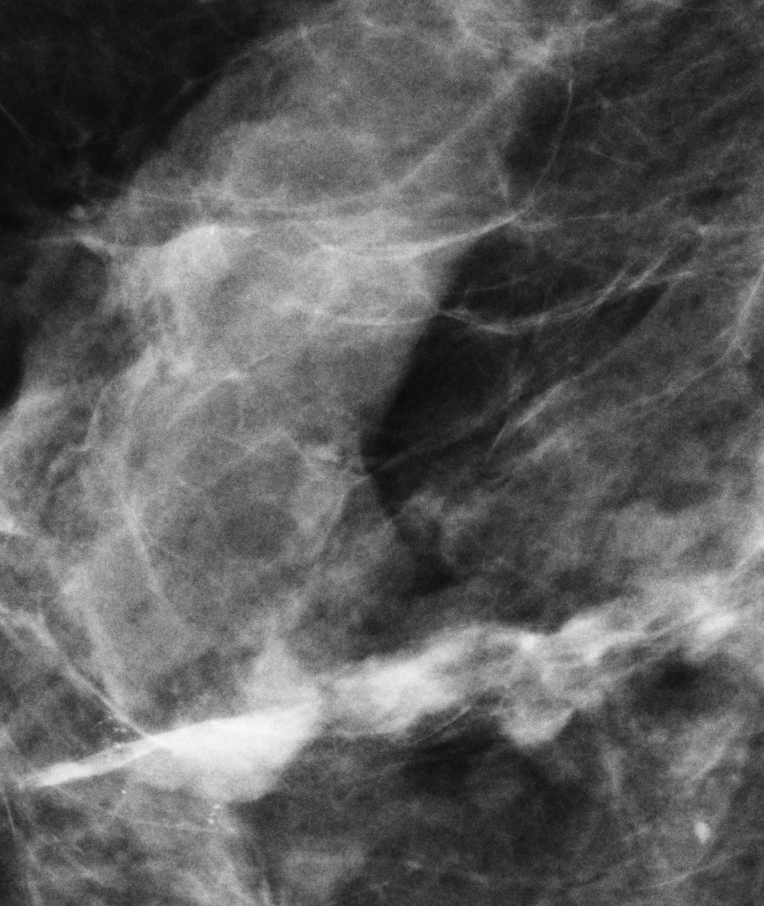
Close-up crop from a mammogram.
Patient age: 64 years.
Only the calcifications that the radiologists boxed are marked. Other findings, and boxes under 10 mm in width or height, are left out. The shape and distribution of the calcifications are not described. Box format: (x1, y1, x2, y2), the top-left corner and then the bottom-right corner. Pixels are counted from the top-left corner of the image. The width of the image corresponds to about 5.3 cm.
In the image, one box marks microcalcifications, at (78, 685, 265, 851).
The box measures about 13 x 12 mm (width x height).